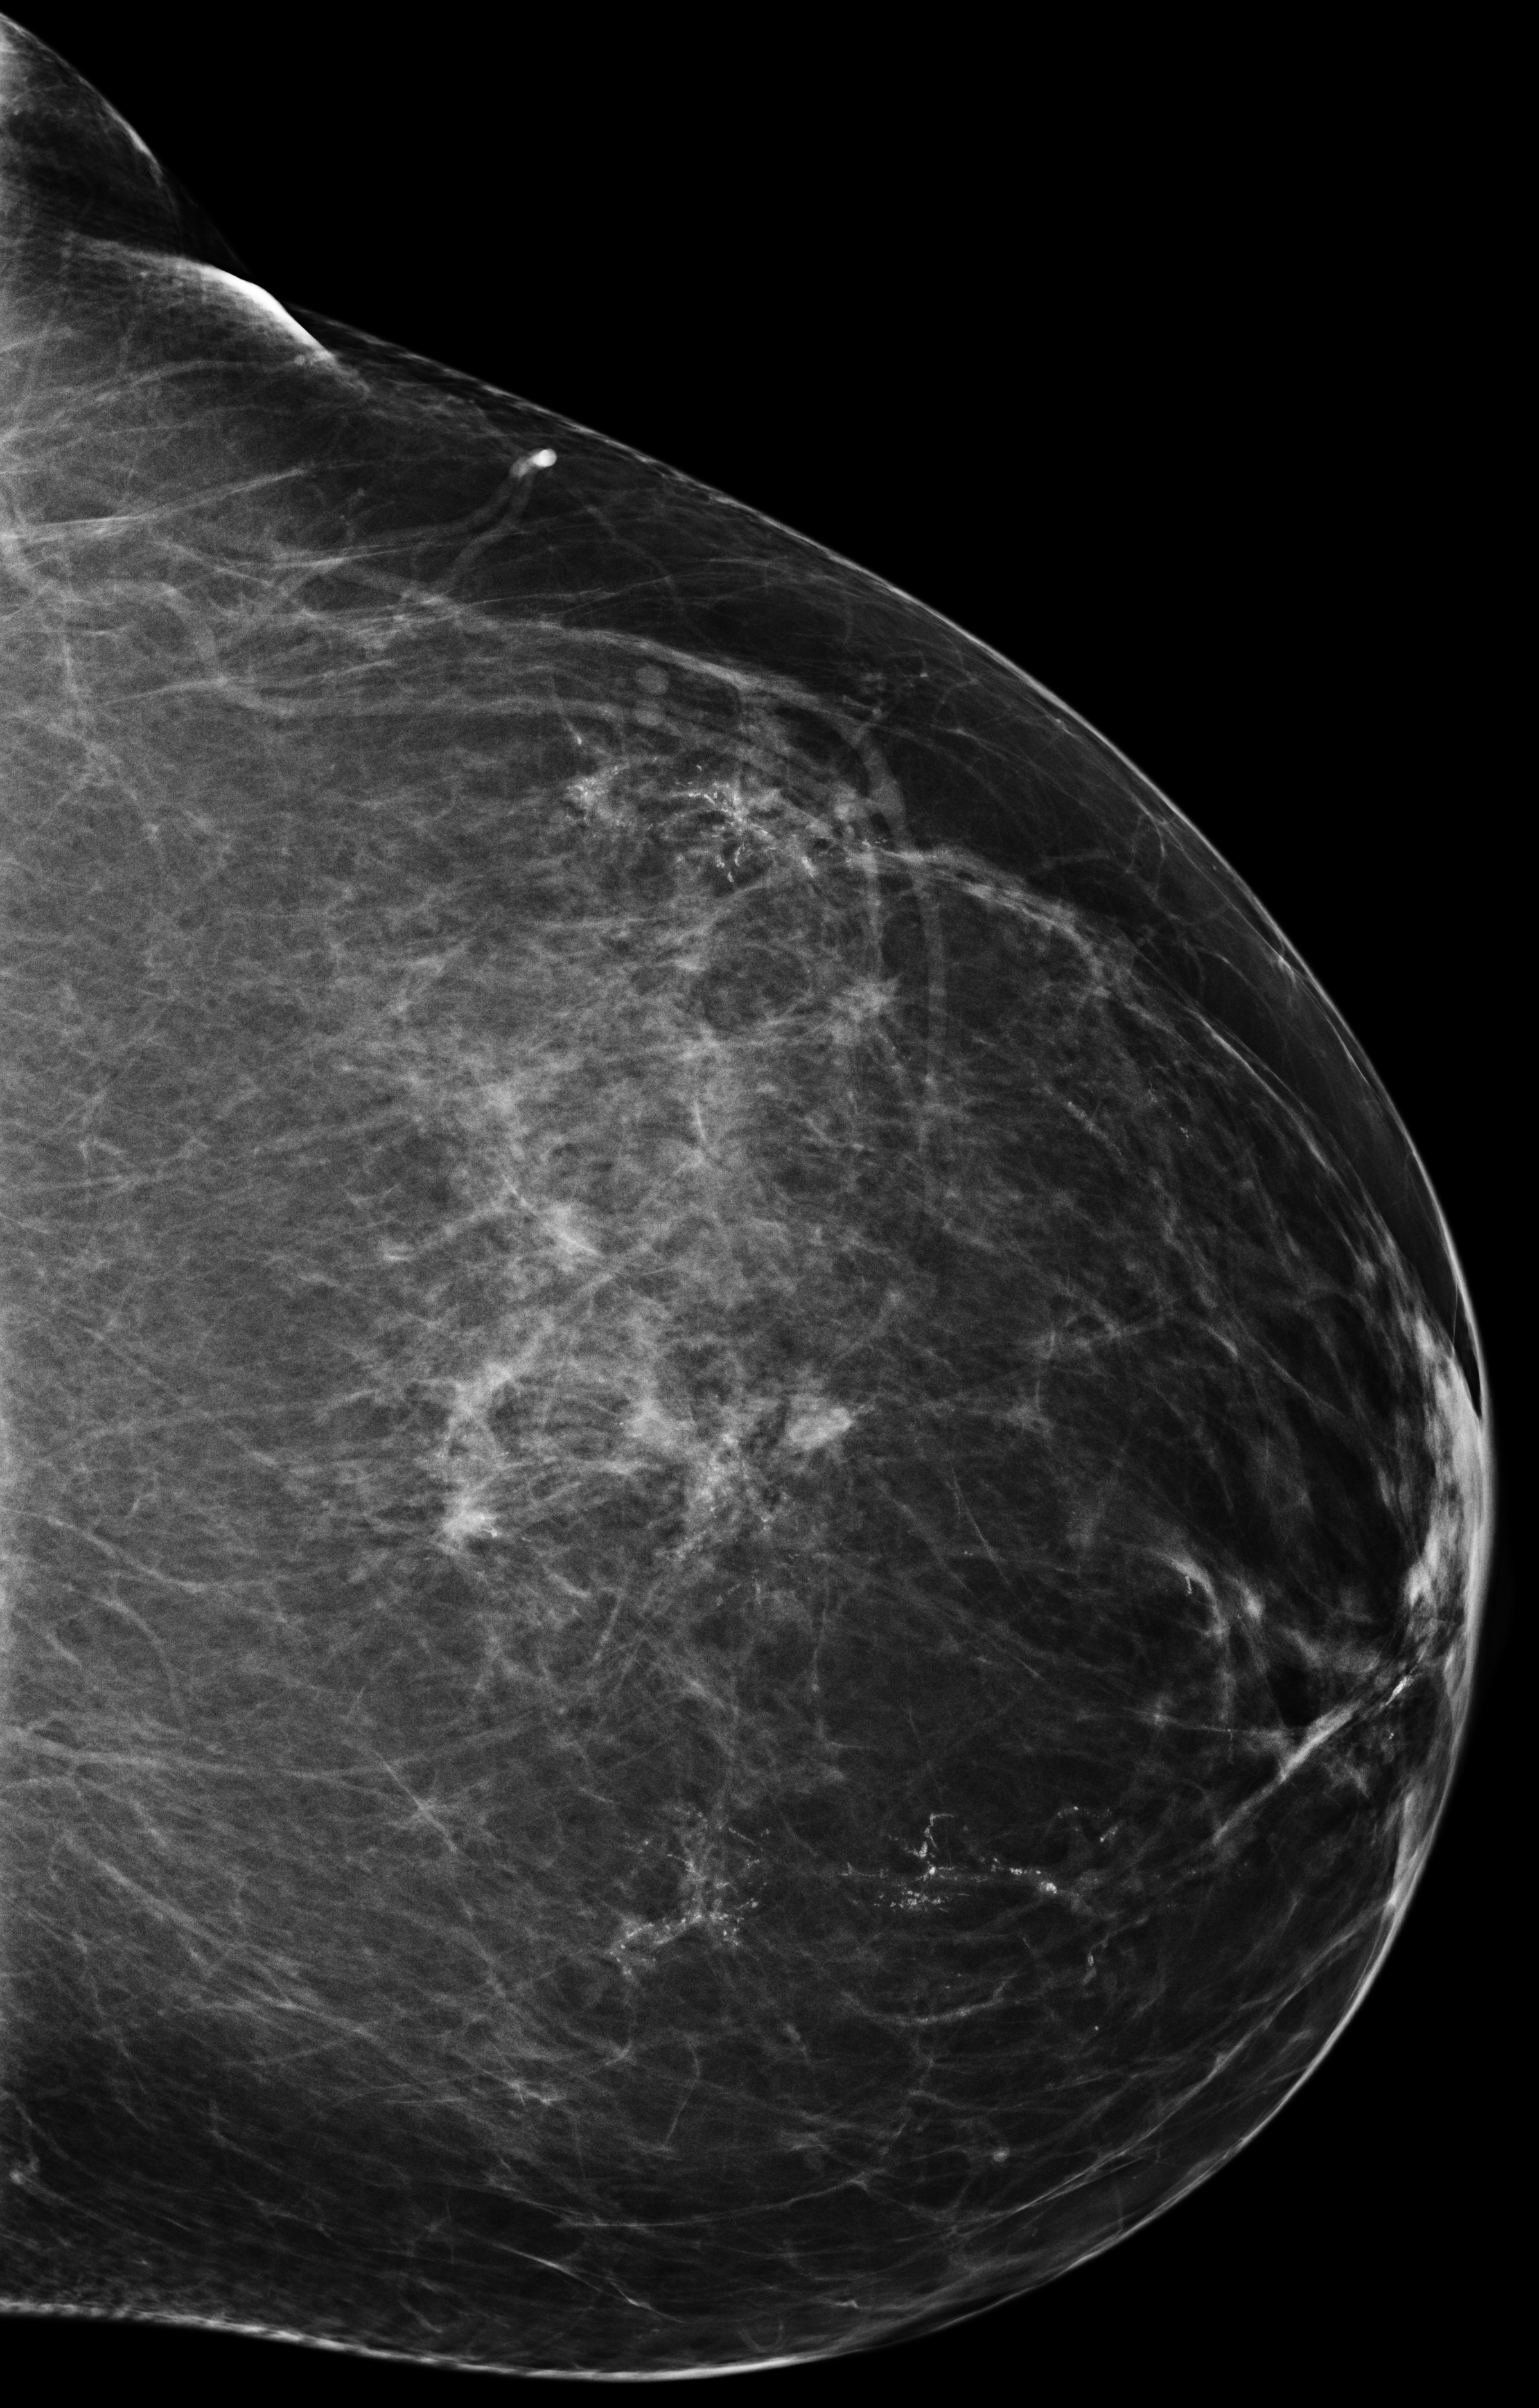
Examination: mammography. Left breast, craniocaudal view.
Mammography unit: Hologic.
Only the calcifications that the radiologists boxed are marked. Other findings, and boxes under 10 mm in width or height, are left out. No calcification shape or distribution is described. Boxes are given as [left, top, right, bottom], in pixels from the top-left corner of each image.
Marked in image 1: microcalcifications, at [470, 1294, 871, 1563], [541, 700, 986, 921] and [592, 1769, 1278, 1992].
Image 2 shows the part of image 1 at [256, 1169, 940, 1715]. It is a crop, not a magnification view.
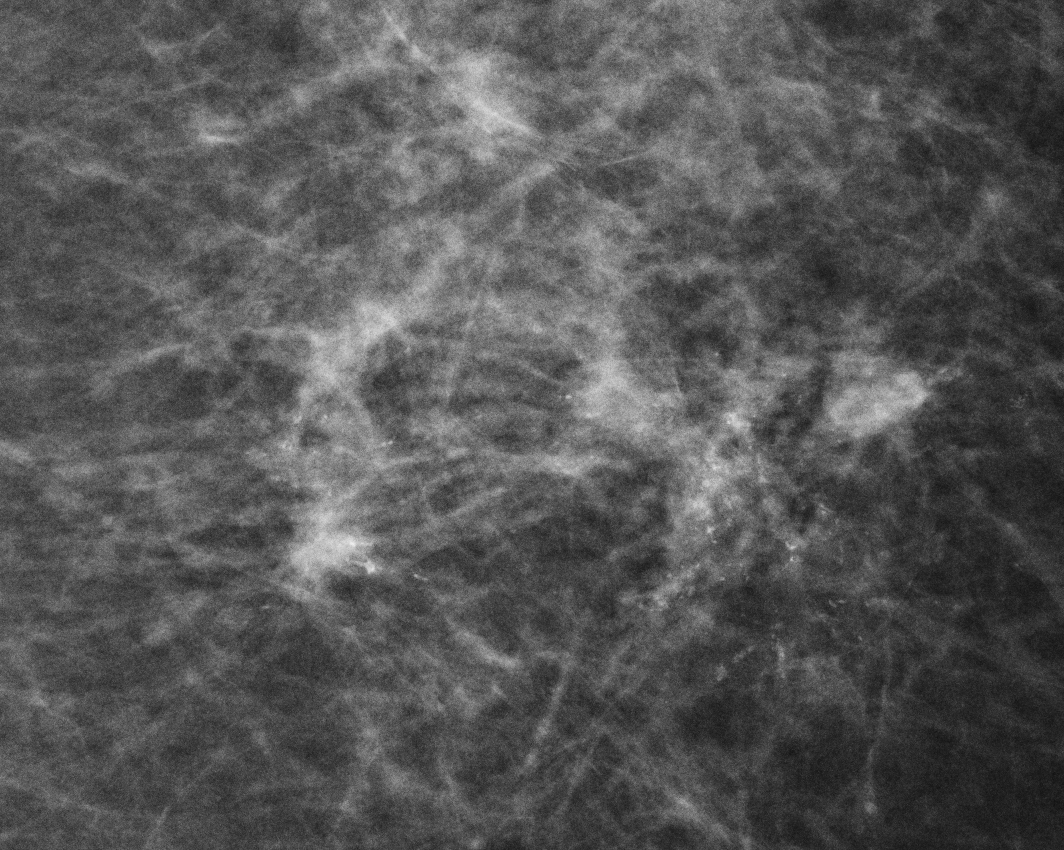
The radiologists marked microcalcifications in image 2: [333, 195, 957, 614].
Image 2 contains the first of the boxes listed for image 1.
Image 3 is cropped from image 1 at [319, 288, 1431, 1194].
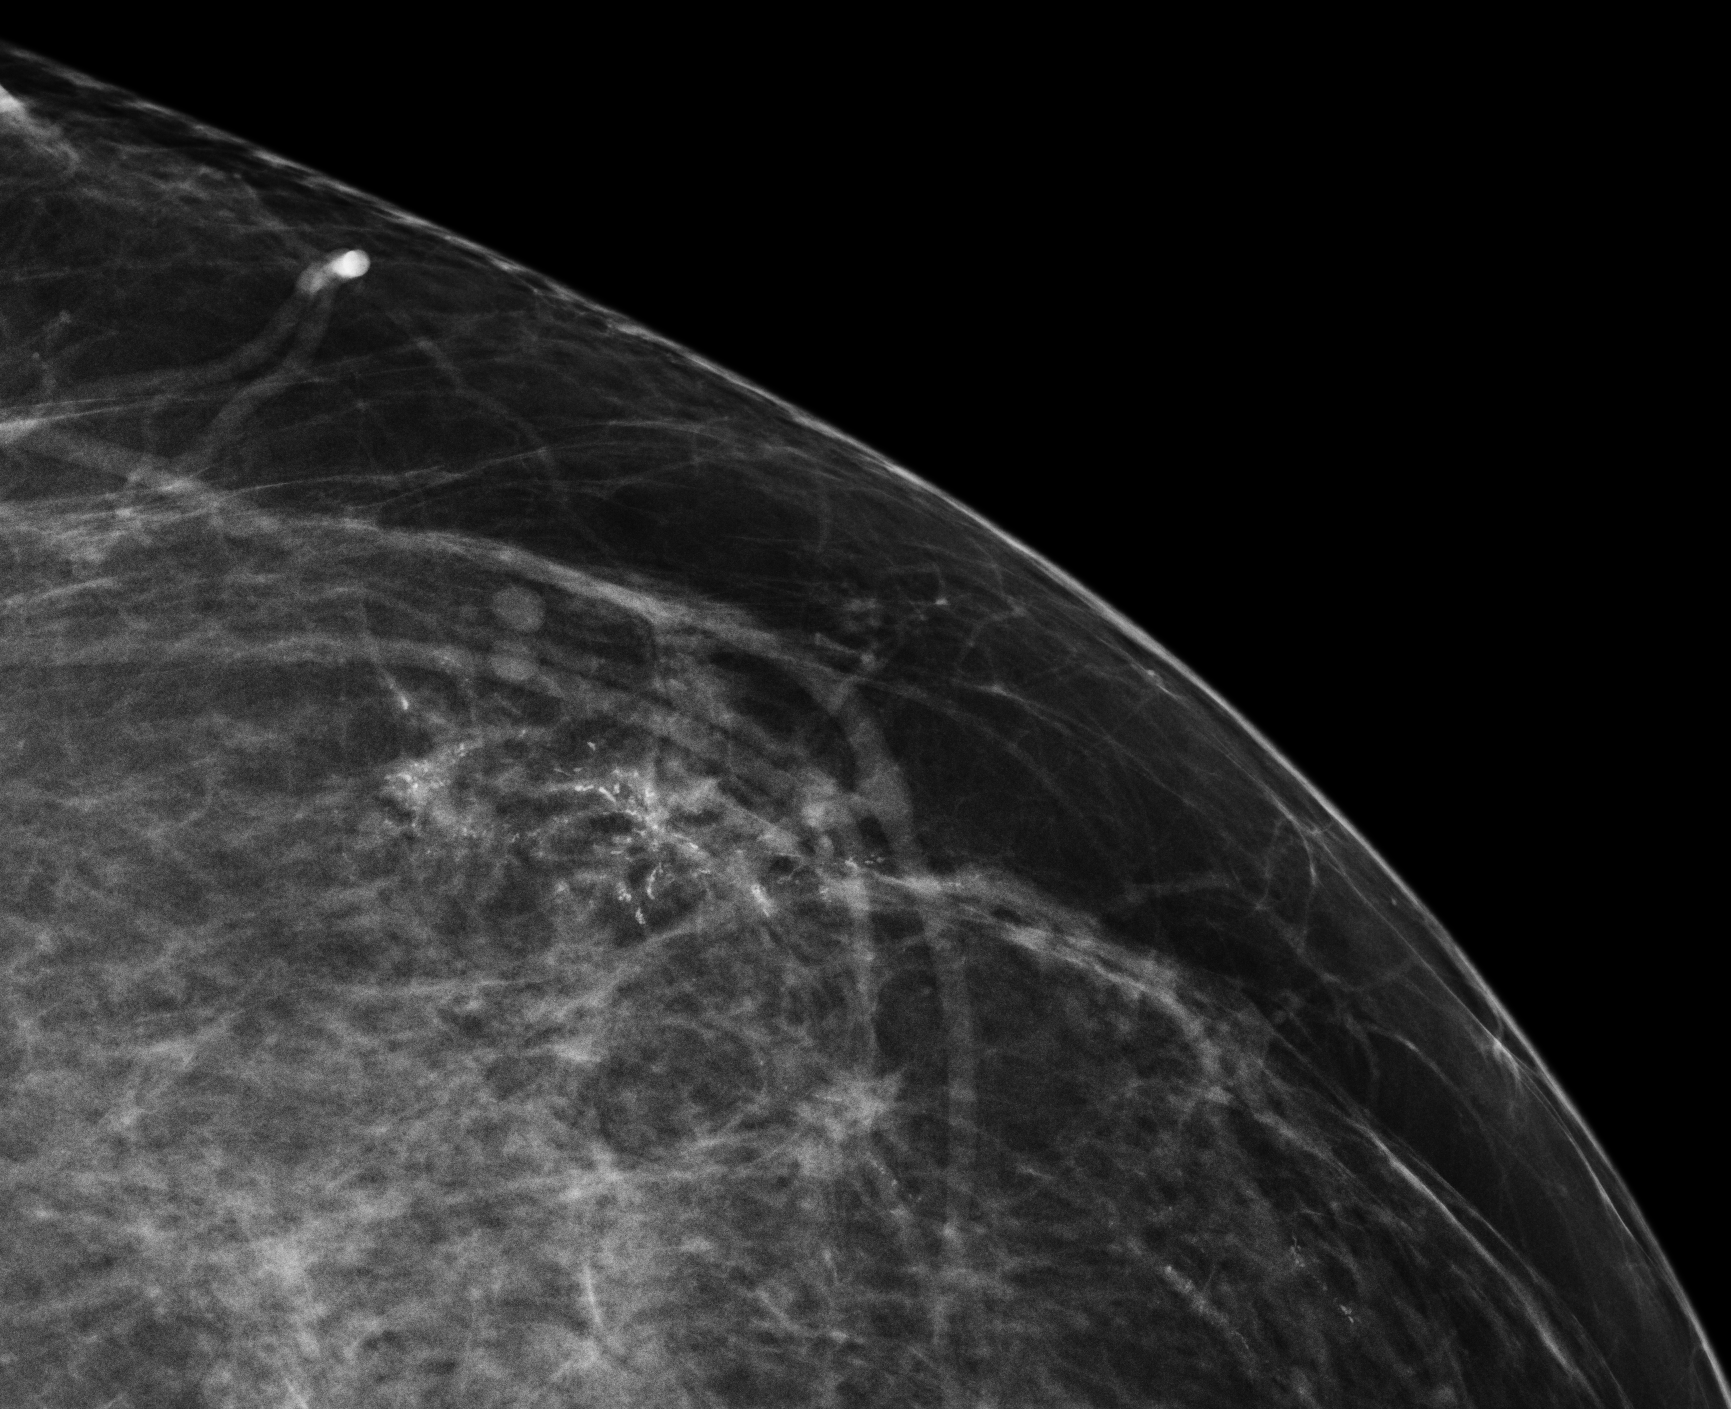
Microcalcifications are marked in image 3 (one box): [346, 640, 1038, 984].
Image 3 contains the second of the boxes listed for image 1.
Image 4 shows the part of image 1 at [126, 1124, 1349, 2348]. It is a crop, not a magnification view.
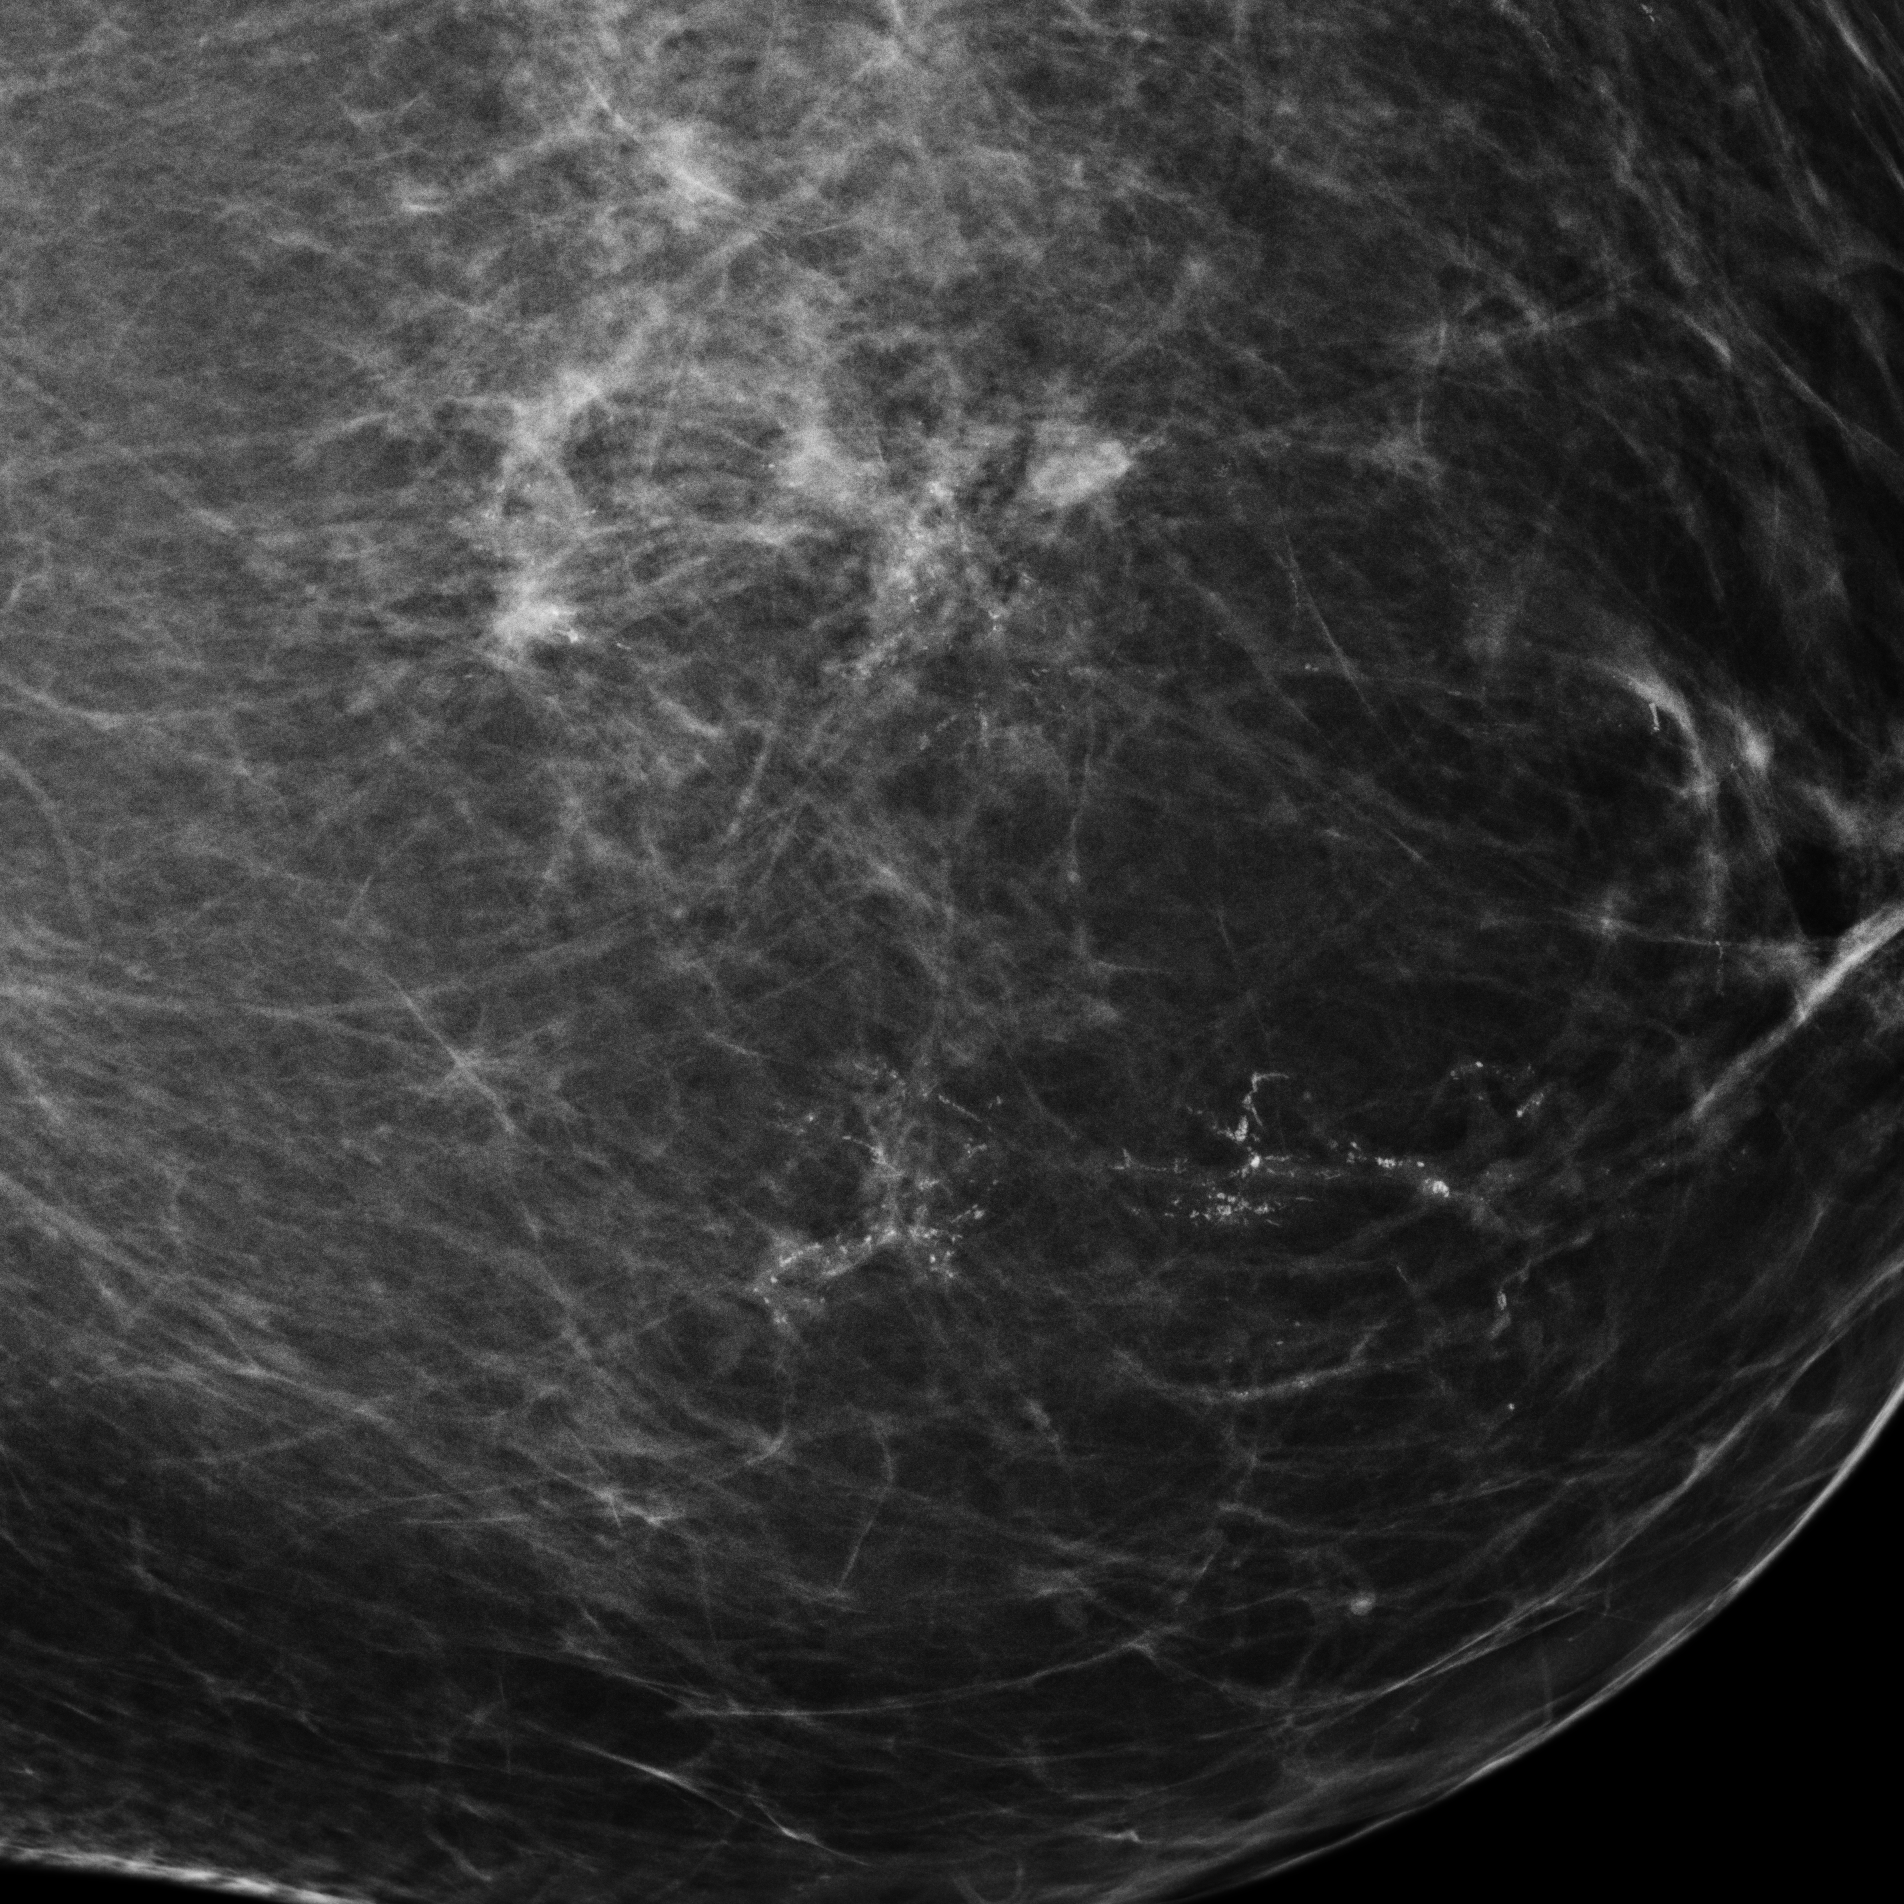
In image 4, the boxes around the marked calcifications lie at [536, 264, 1160, 683] and [726, 1003, 1794, 1351].
Image 4 contains the first and third of the boxes listed for image 1.